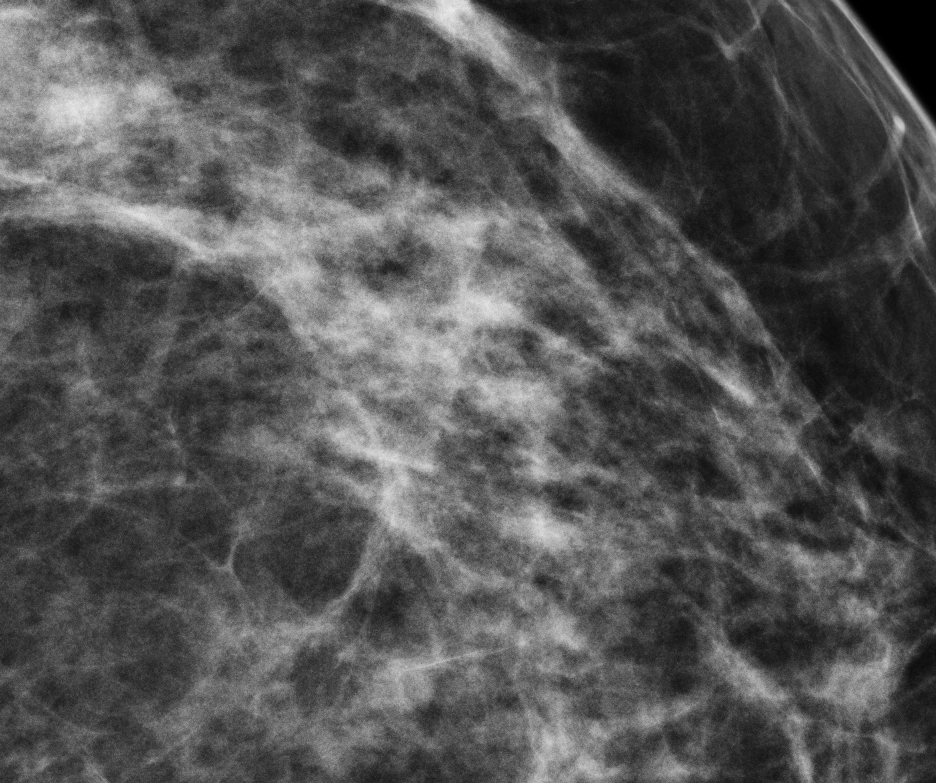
Part of a mammogram, cropped from the full view.
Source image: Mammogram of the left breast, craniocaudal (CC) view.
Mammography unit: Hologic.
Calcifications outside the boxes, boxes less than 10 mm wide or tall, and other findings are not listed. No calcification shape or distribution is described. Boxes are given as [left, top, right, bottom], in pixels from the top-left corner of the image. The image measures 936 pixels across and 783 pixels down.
Marked: calcifications, at [133, 140, 369, 313].